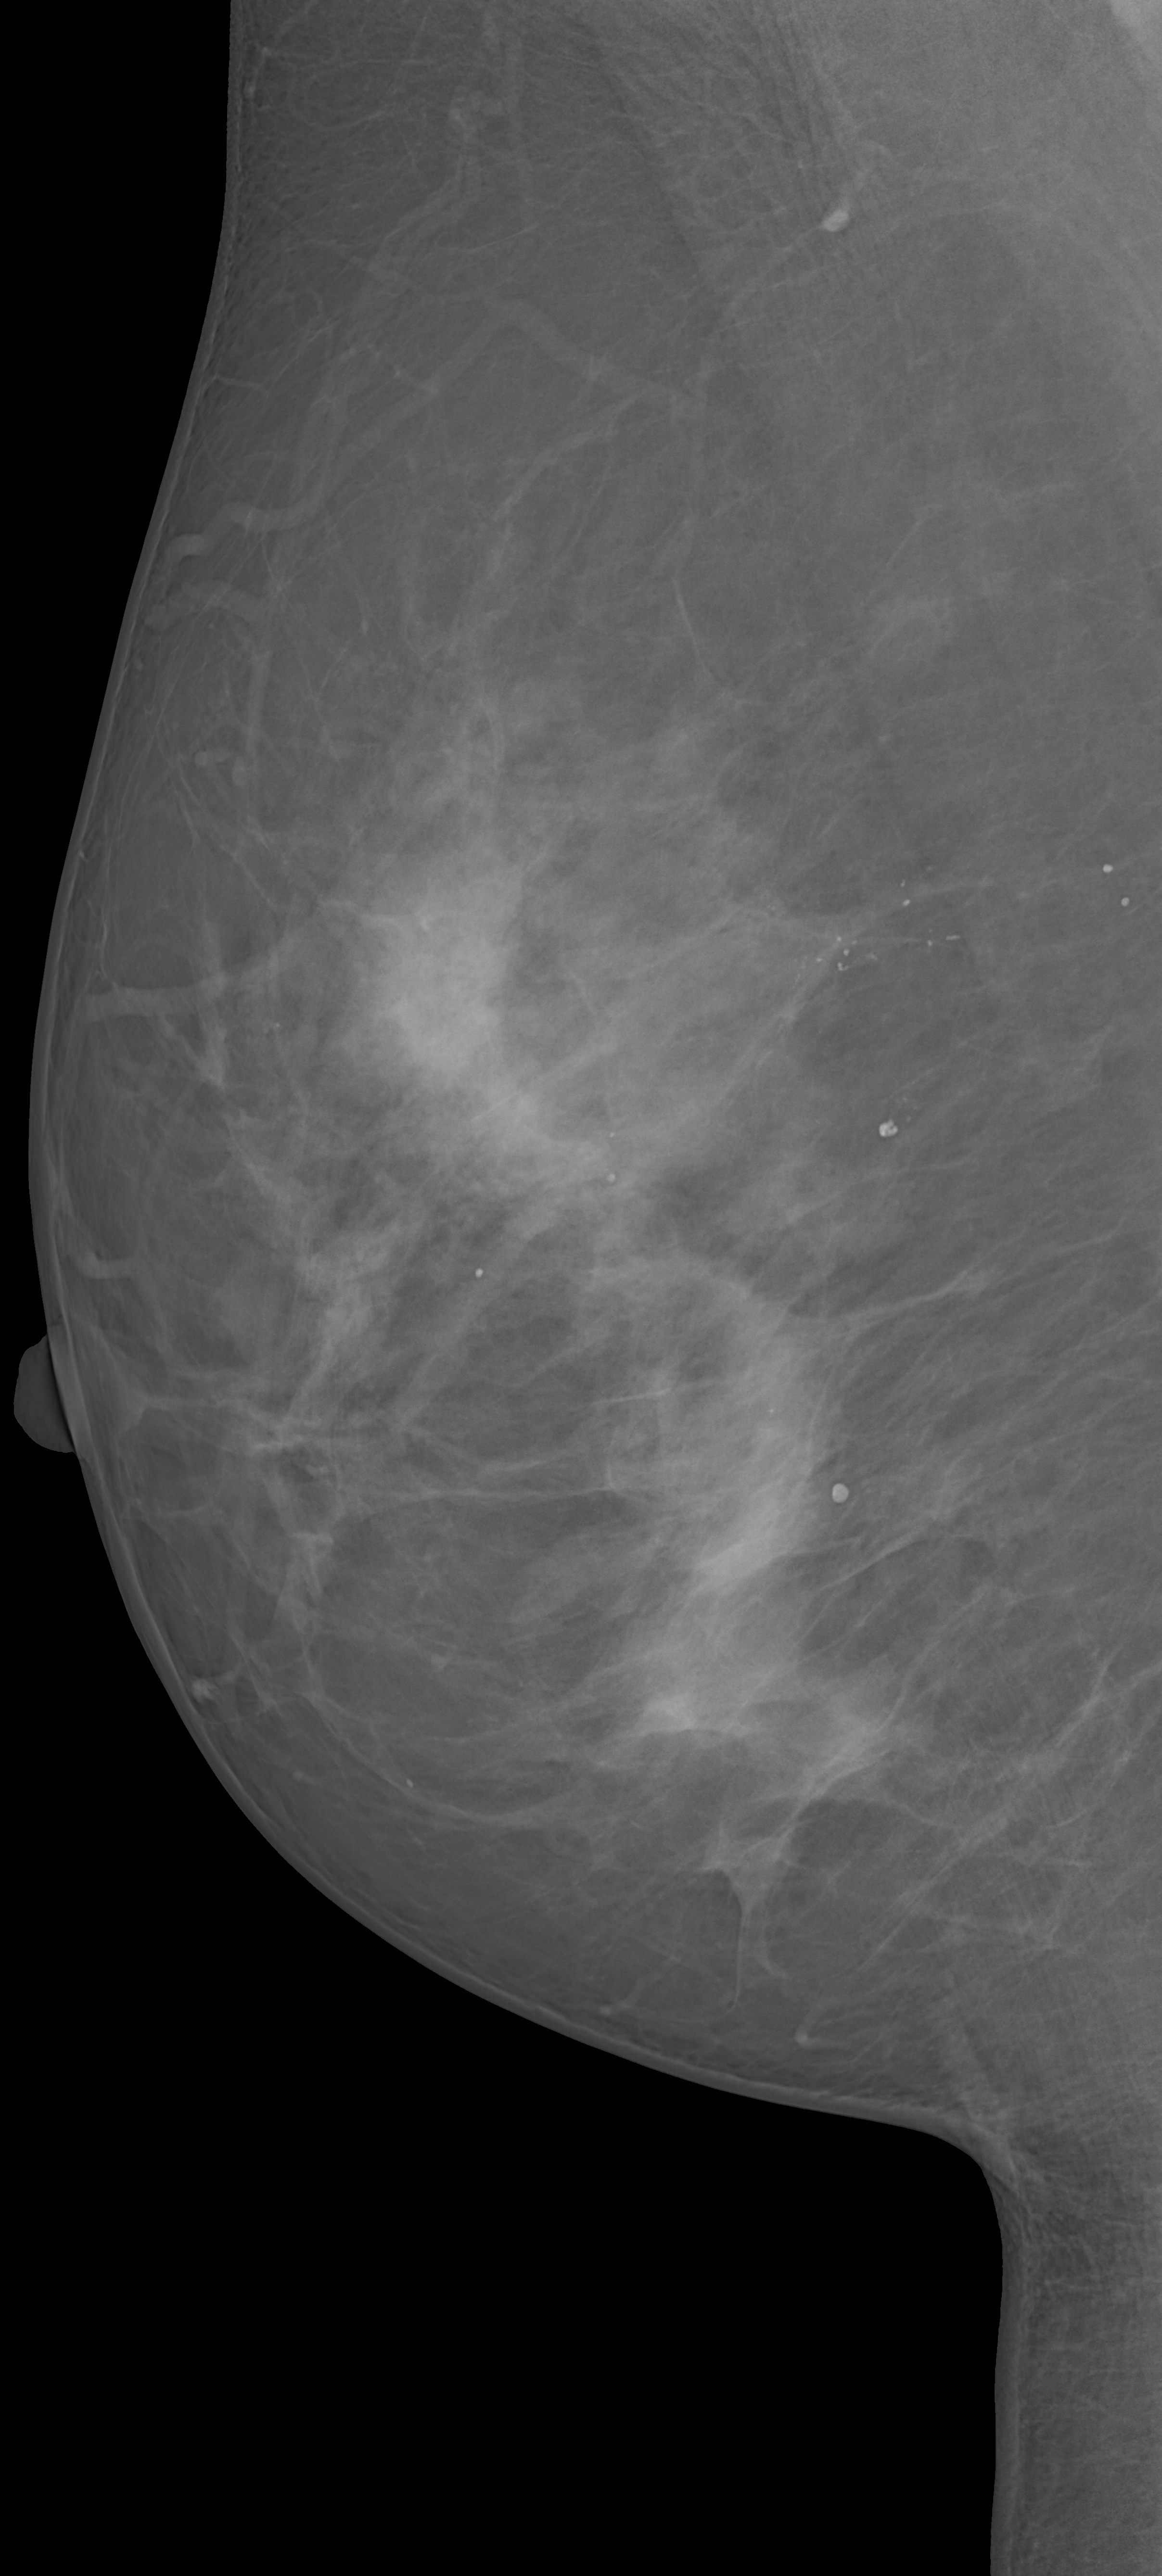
Examination: mammography. Right breast, MLO view.
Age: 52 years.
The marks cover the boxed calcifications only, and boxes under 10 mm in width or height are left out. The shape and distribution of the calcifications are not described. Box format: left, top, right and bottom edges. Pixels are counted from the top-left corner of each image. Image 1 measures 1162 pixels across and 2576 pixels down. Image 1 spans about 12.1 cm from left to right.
Marked calcifications in image 1: (left=746, top=876, right=962, bottom=1007)
Box size (width x height): about 22 x 14 mm
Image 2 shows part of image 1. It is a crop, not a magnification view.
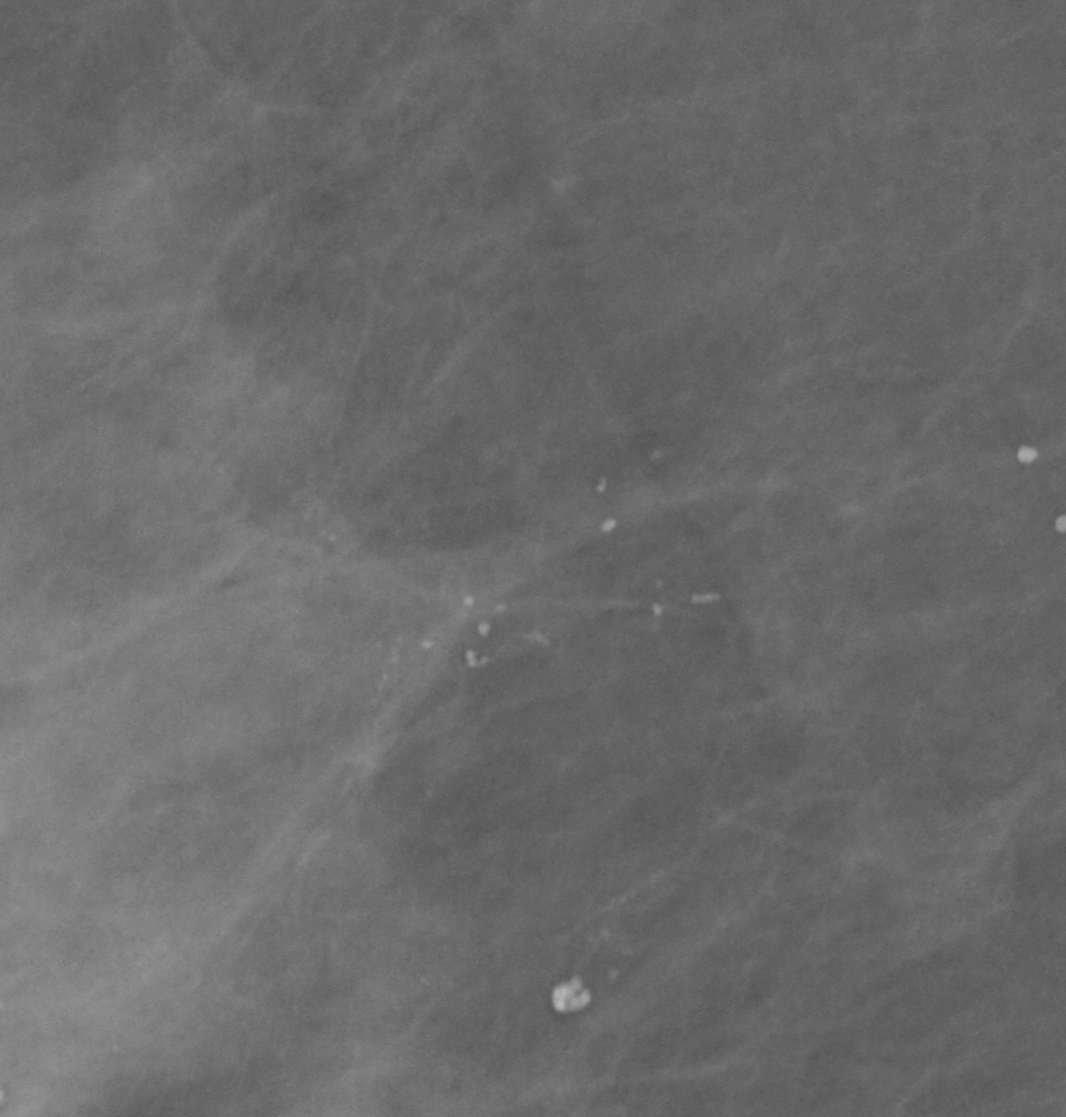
Marked calcifications in image 2: (left=276, top=471, right=725, bottom=742)